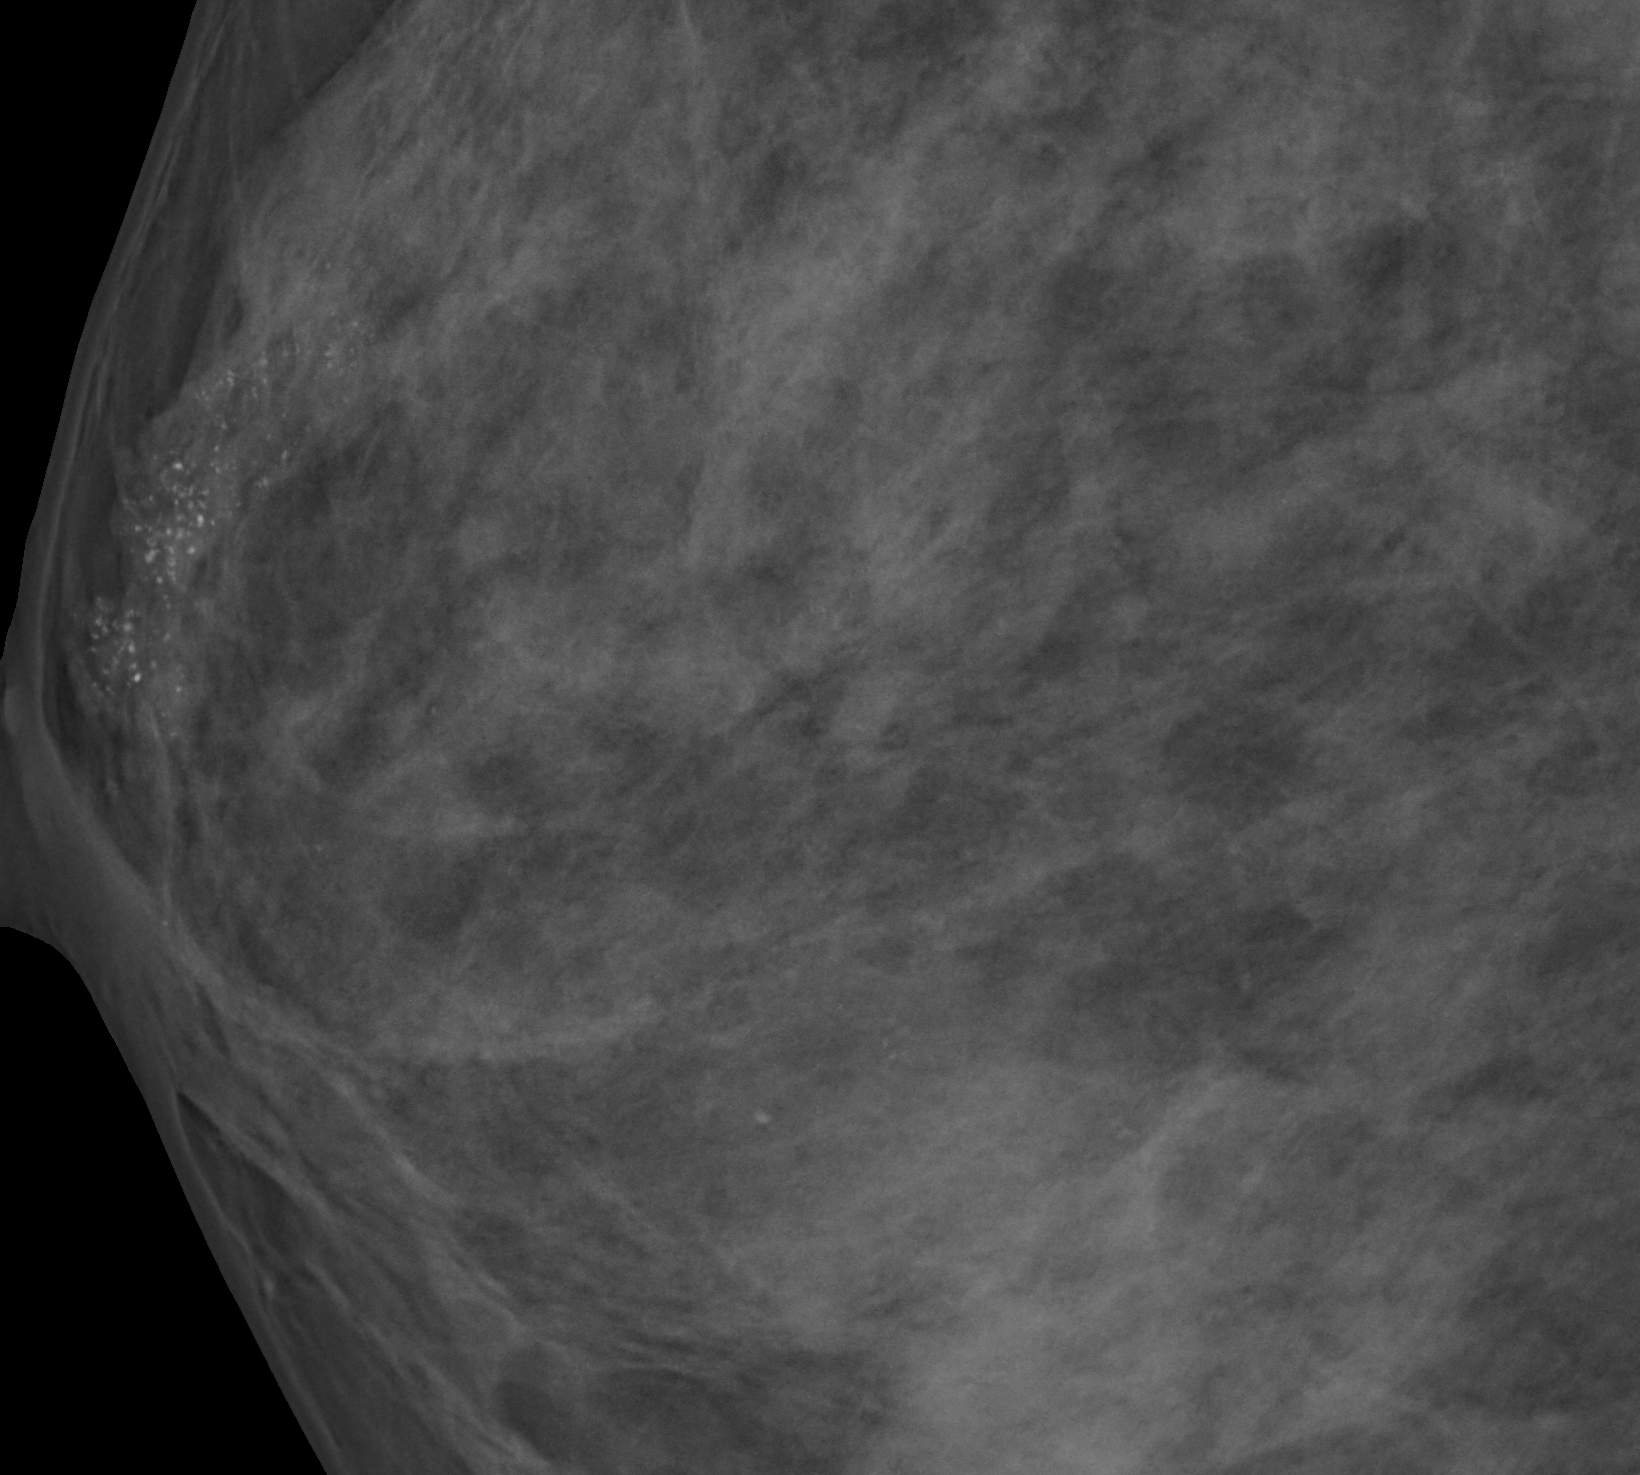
Cropped detail of a digital mammogram.
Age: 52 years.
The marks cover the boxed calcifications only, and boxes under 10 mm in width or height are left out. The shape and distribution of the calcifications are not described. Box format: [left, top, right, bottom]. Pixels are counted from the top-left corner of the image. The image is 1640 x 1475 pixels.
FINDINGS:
The radiologists marked calcifications: [68, 270, 392, 747].